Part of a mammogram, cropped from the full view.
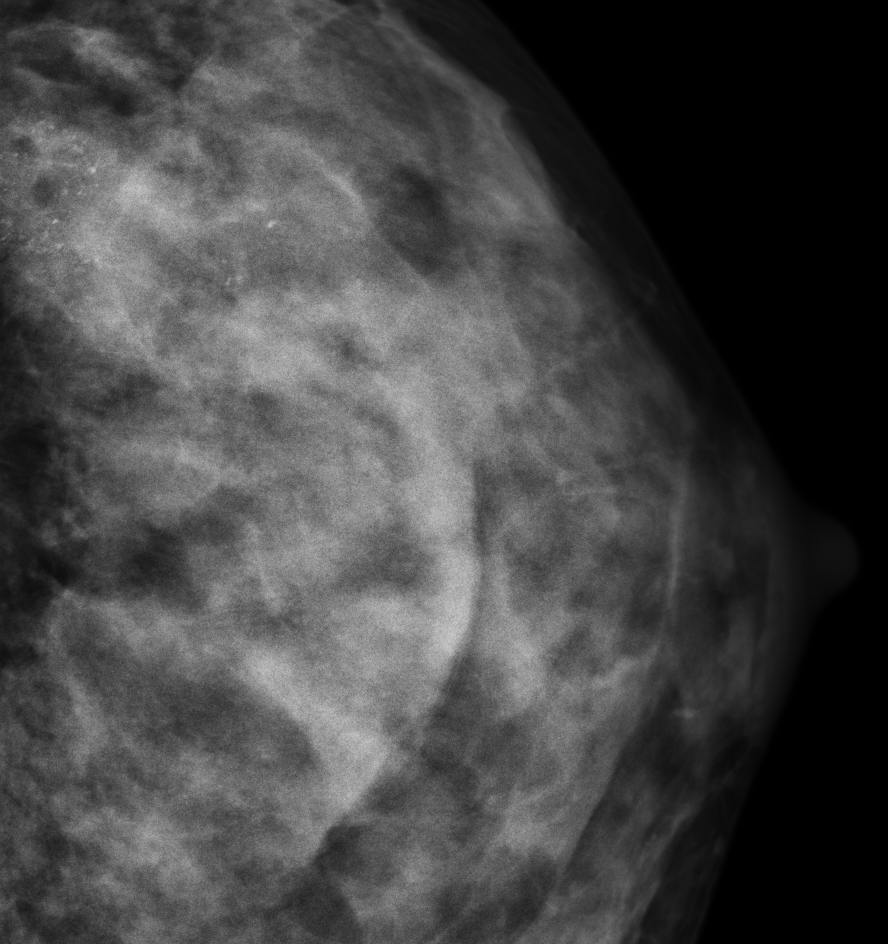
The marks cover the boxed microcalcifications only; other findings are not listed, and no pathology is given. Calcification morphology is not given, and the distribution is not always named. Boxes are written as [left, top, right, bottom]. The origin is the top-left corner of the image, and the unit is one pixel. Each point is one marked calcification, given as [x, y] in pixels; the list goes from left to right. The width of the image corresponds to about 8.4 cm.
Marked microcalcifications: [1, 106, 281, 291]
Box size (width x height): about 26 x 17 mm
Number of individually marked calcifications: 8
Positions: [15, 154]; [51, 126]; [55, 221]; [59, 246]; [79, 193]; [93, 170]; [227, 283]; [270, 224]